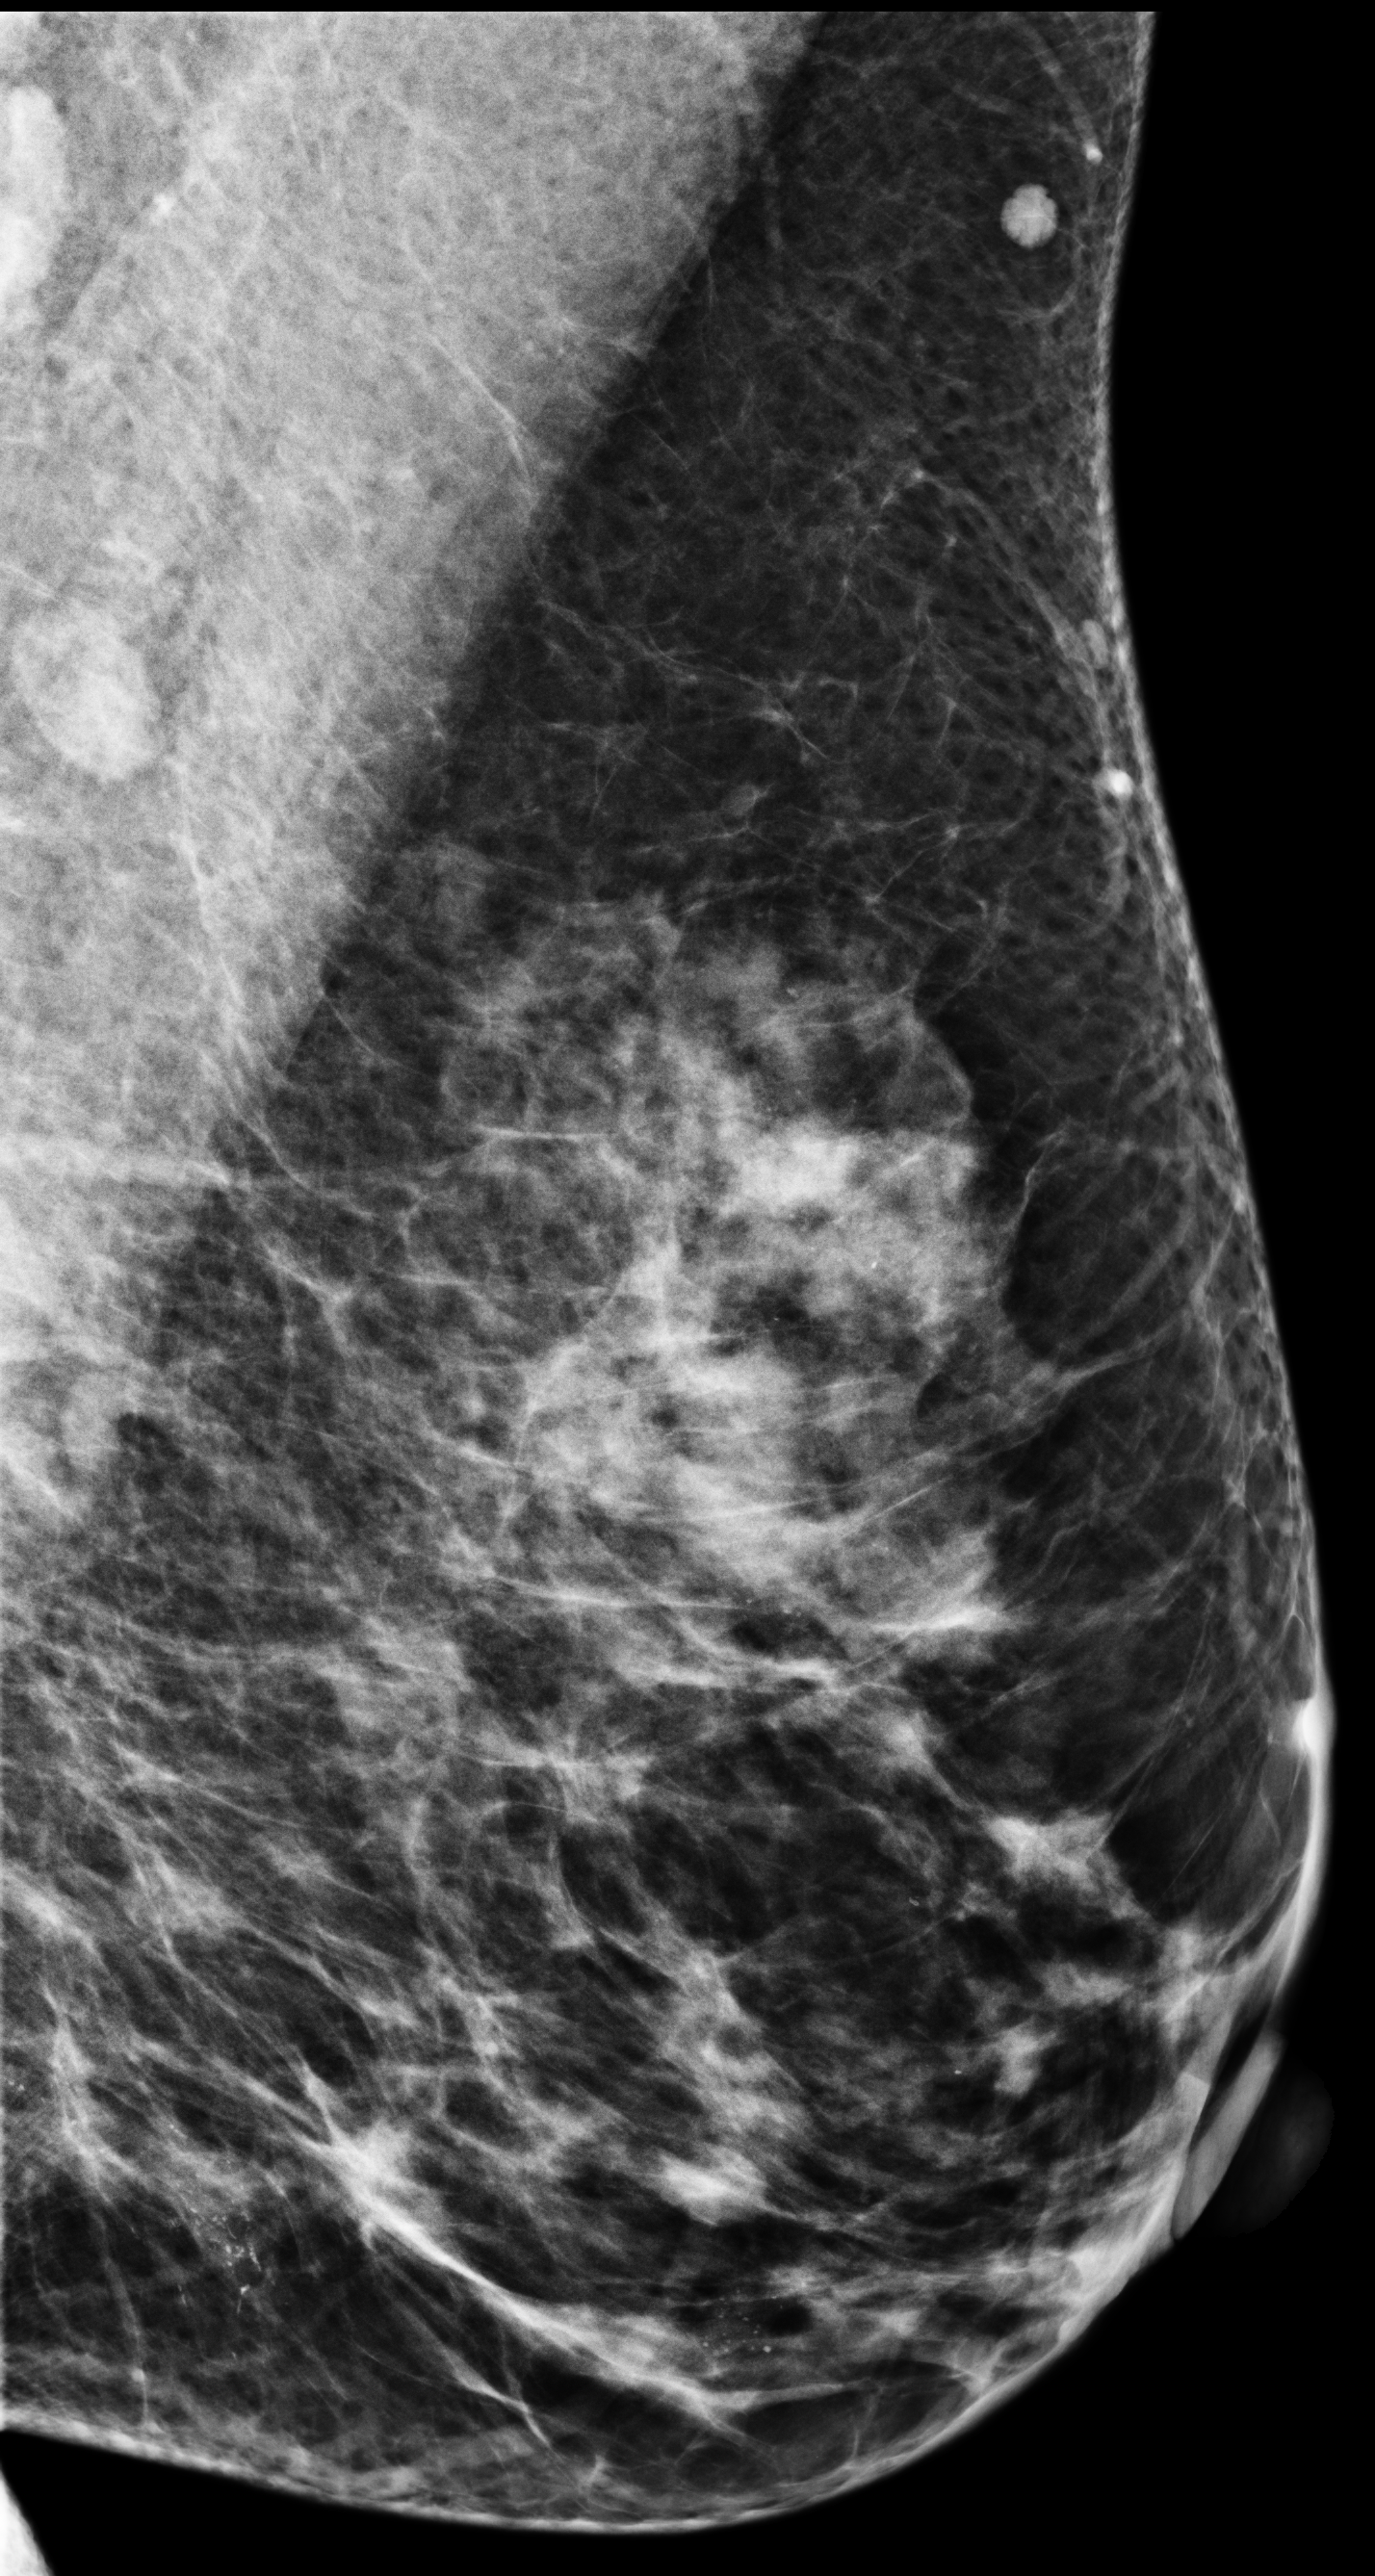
Left mediolateral oblique mammogram.
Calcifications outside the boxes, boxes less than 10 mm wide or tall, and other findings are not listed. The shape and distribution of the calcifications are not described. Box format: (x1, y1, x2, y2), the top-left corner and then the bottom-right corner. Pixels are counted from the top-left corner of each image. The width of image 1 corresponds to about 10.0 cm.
Calcifications are marked in image 1 (one box): (5, 2067, 299, 2368).
Size of the box: about 21 x 22 mm (width x height).
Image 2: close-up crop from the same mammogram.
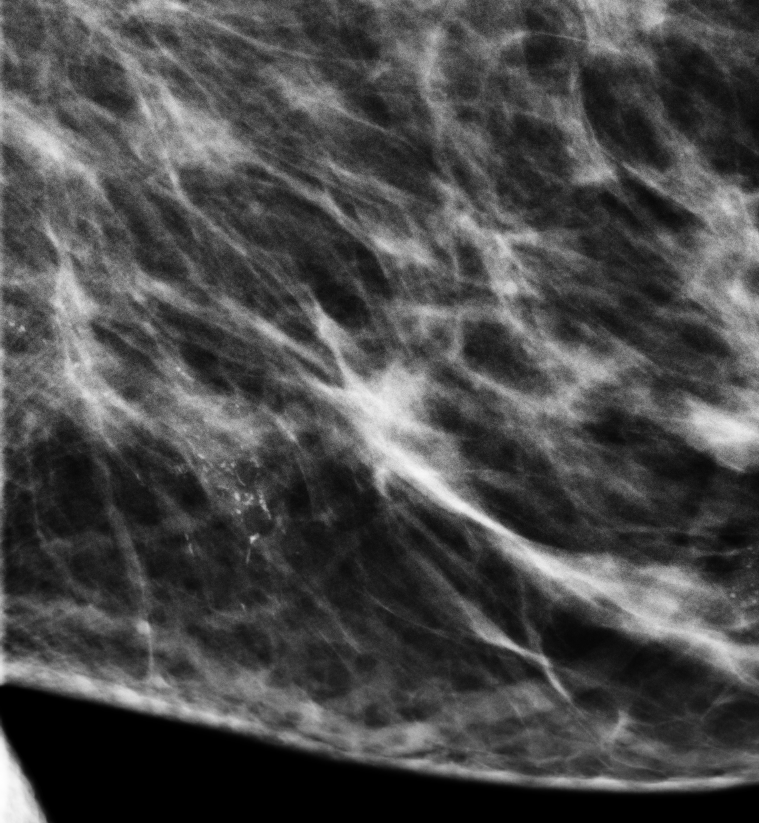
Within this crop (image 2) the box around the marked calcifications lies at (5, 307, 311, 620).